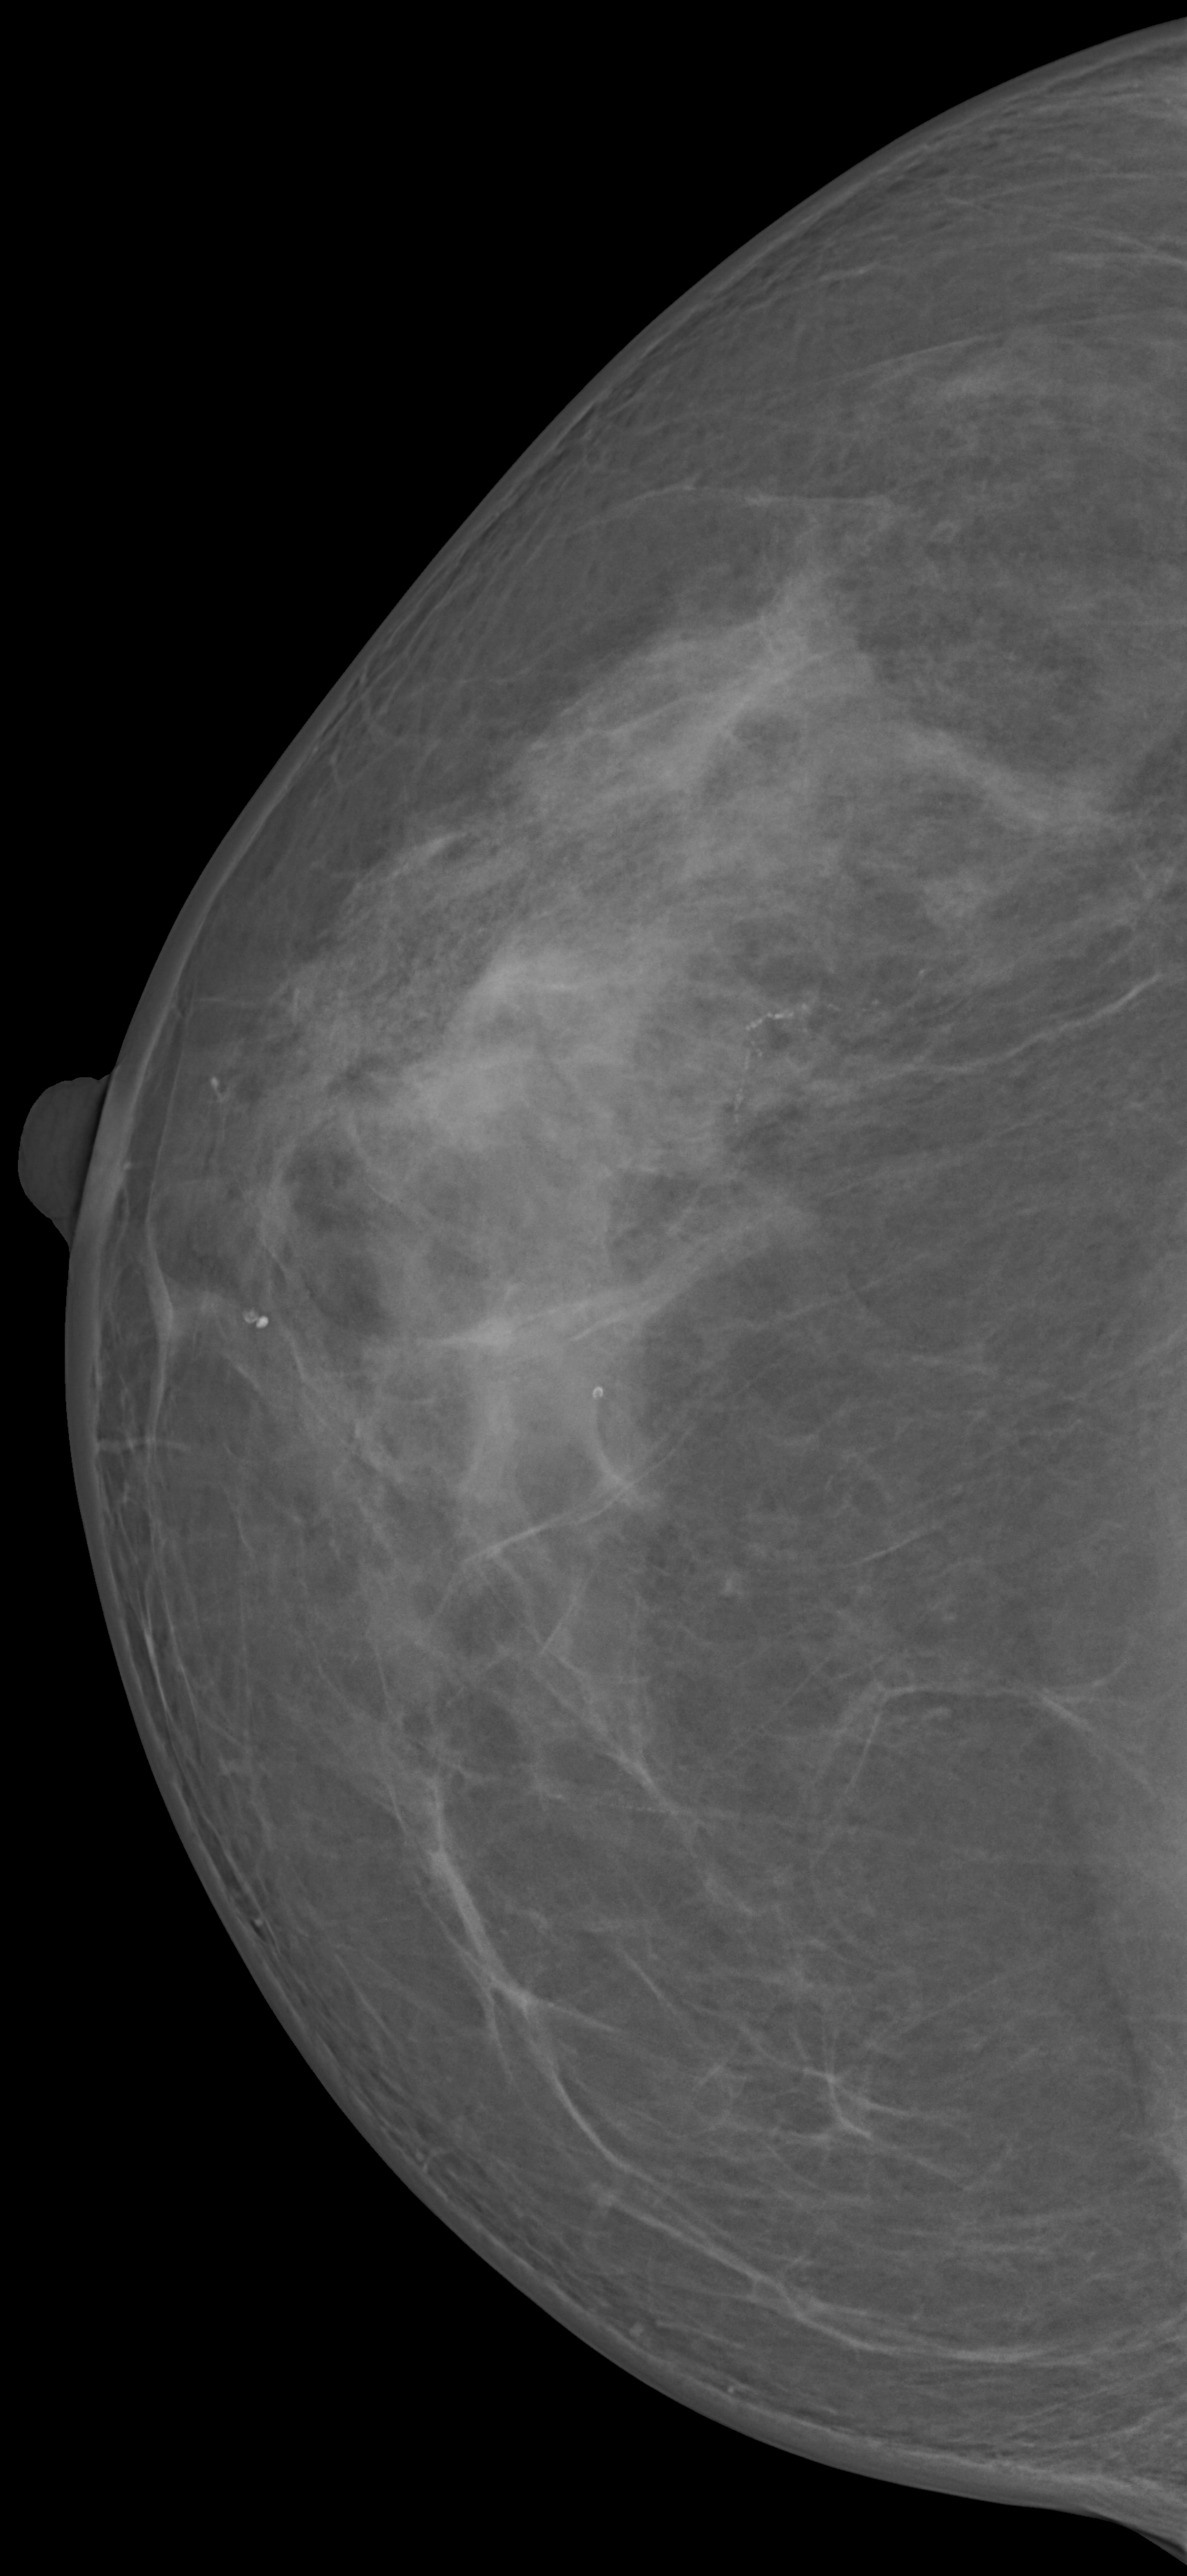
Right craniocaudal mammogram.
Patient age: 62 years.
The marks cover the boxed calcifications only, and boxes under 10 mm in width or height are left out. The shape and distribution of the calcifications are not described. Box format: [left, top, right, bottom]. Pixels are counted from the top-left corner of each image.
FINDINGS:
Marked in image 1: calcifications, at [724, 951, 946, 1145].
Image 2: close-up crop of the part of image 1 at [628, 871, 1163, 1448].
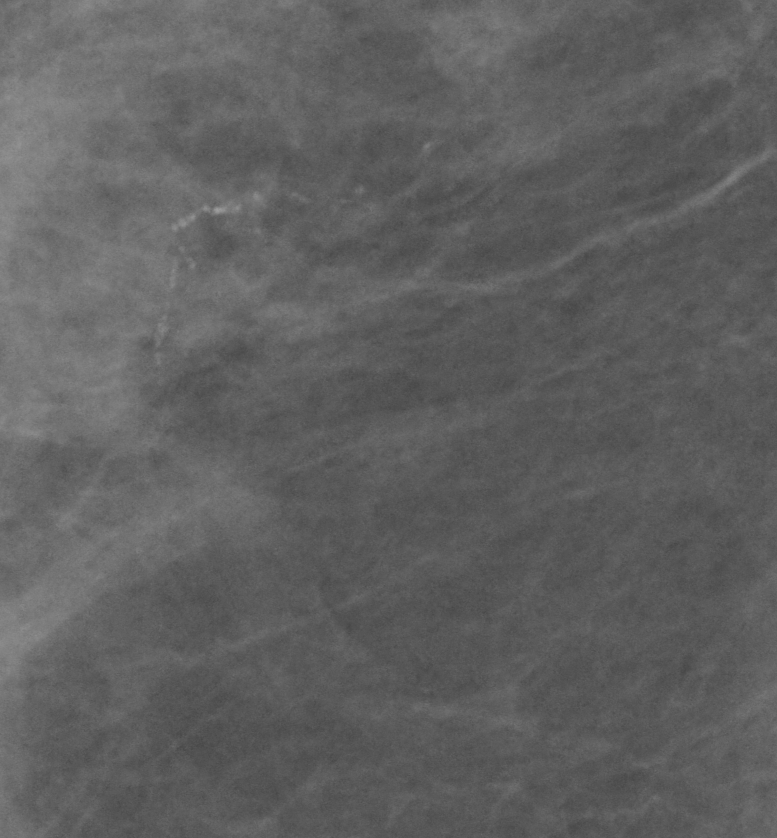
Within this crop (image 2) the box around the marked calcifications lies at [140, 115, 462, 398].